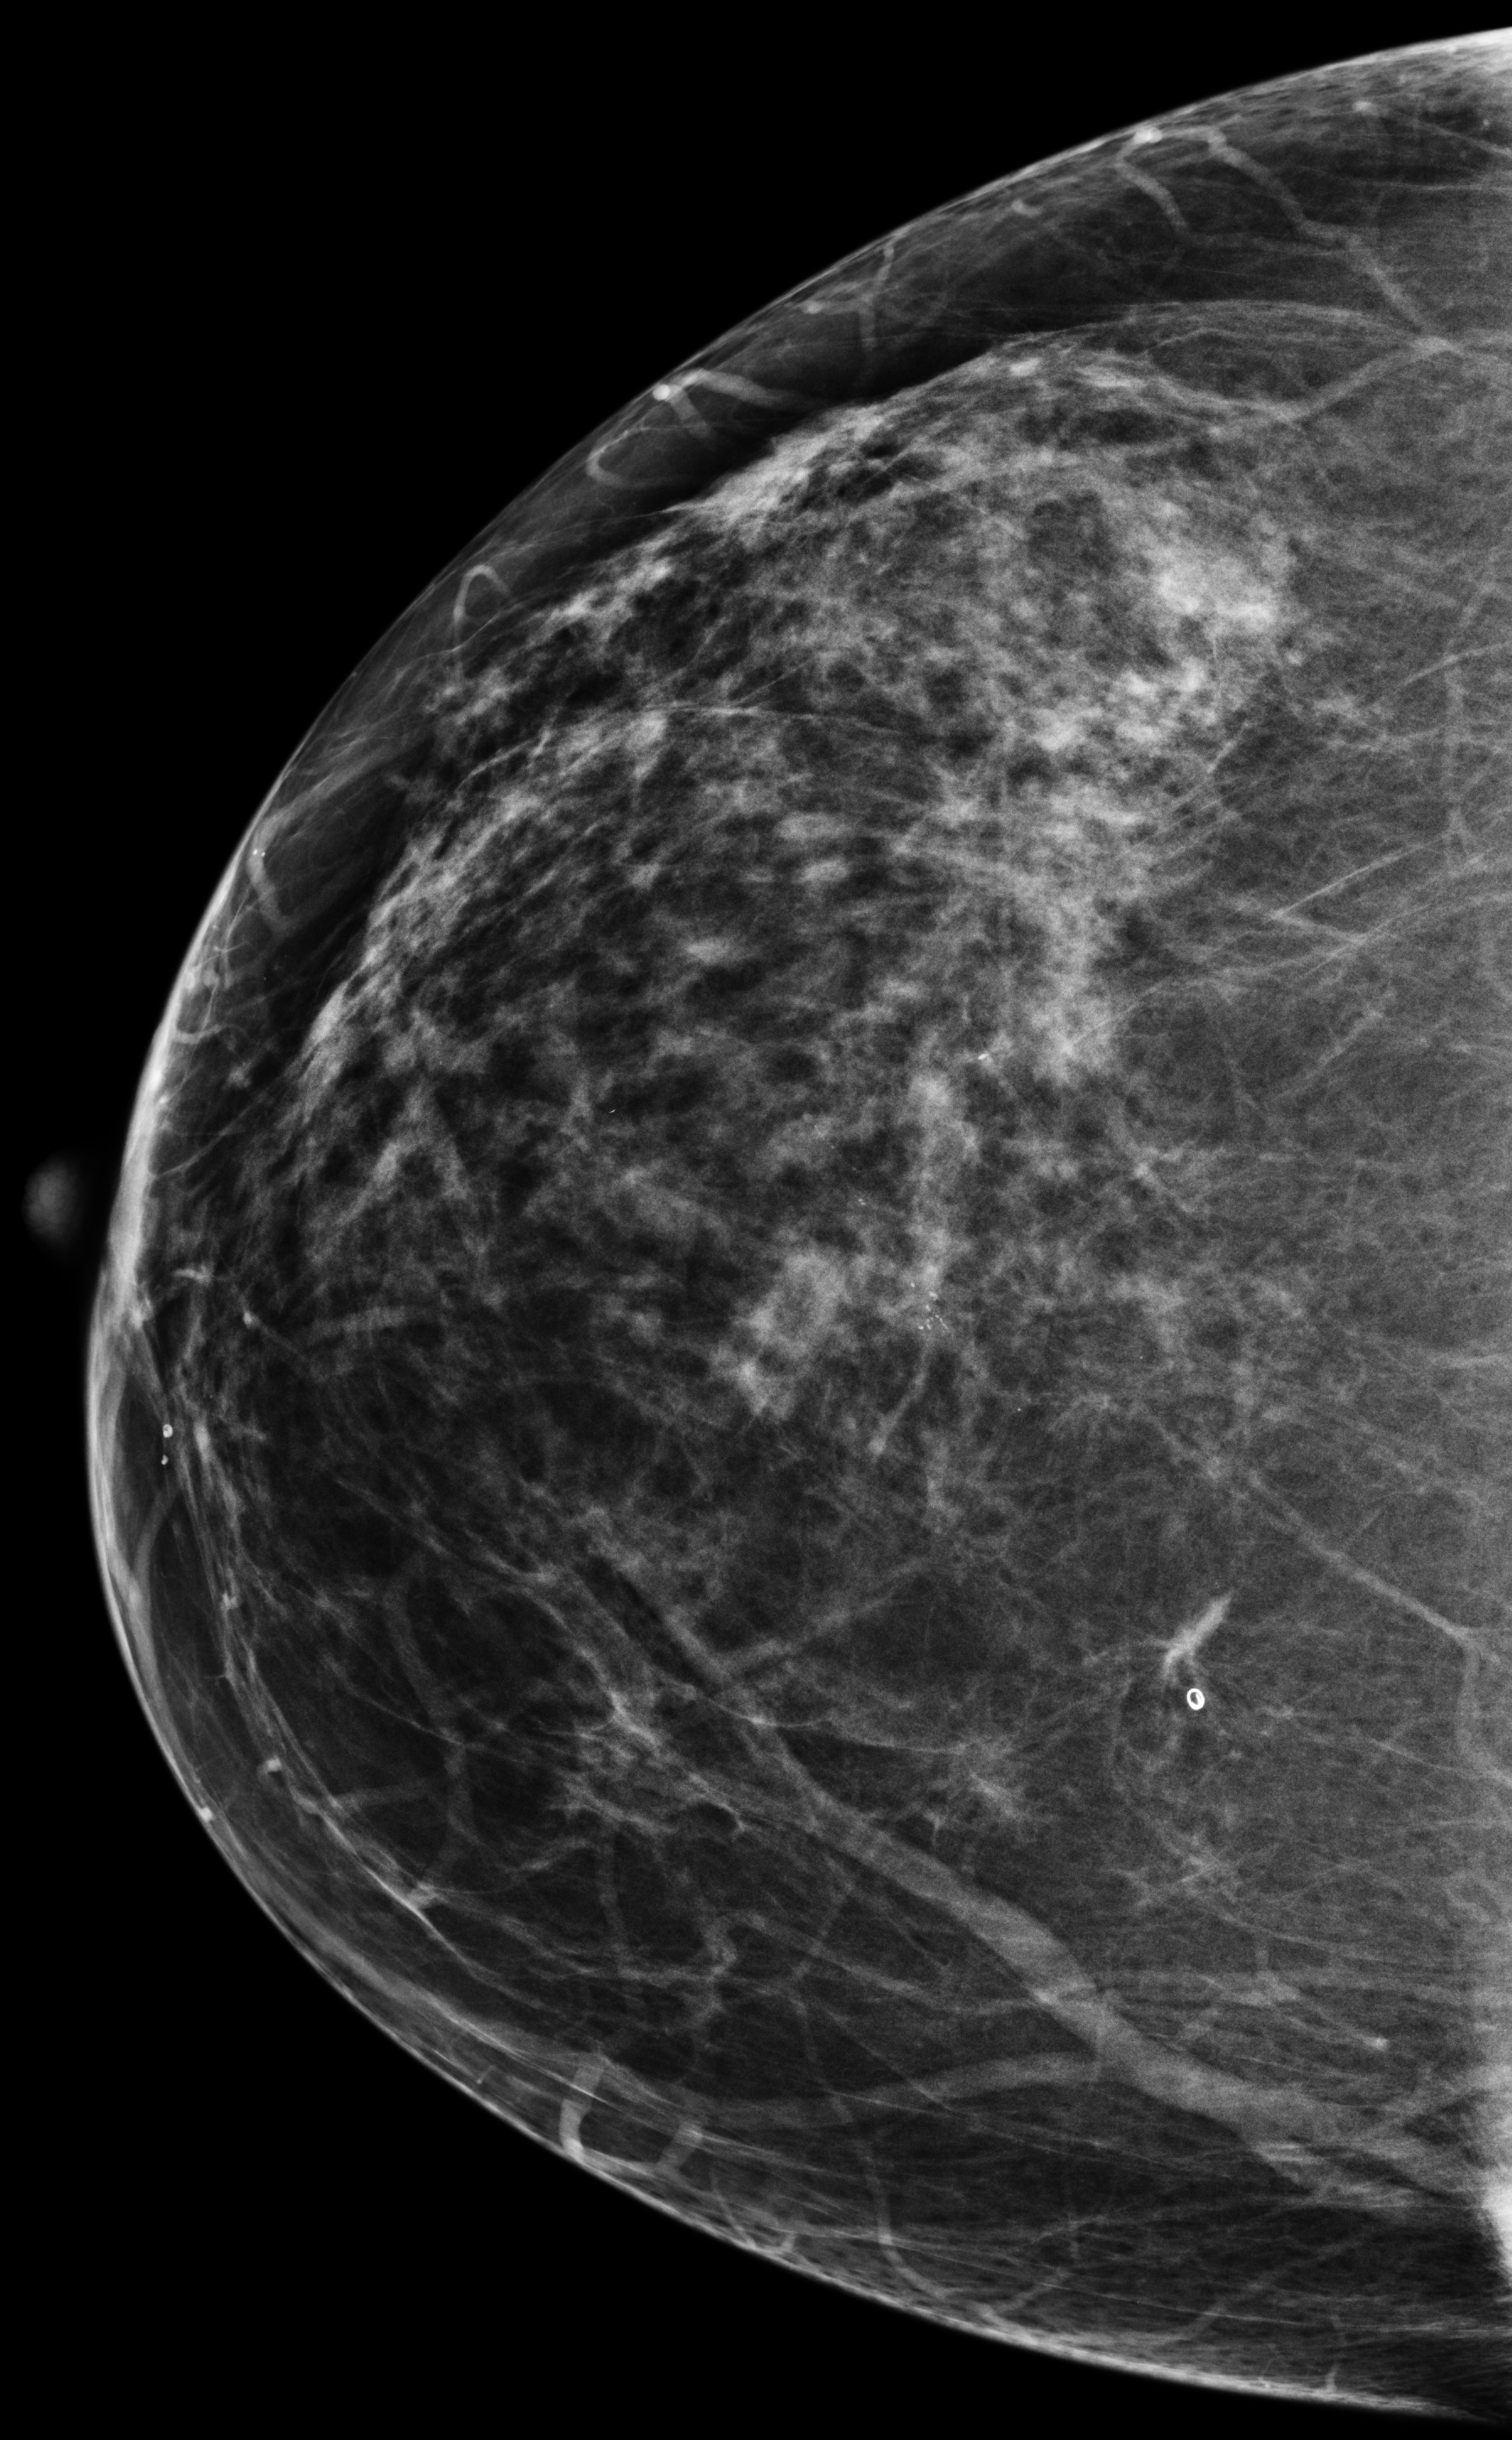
Digital mammography, right breast, CC projection.
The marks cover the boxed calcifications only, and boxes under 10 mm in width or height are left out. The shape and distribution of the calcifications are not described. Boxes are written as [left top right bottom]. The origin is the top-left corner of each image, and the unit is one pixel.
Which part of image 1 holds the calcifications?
Microcalcifications are marked in image 1 (one box): [792 1109 959 1342].
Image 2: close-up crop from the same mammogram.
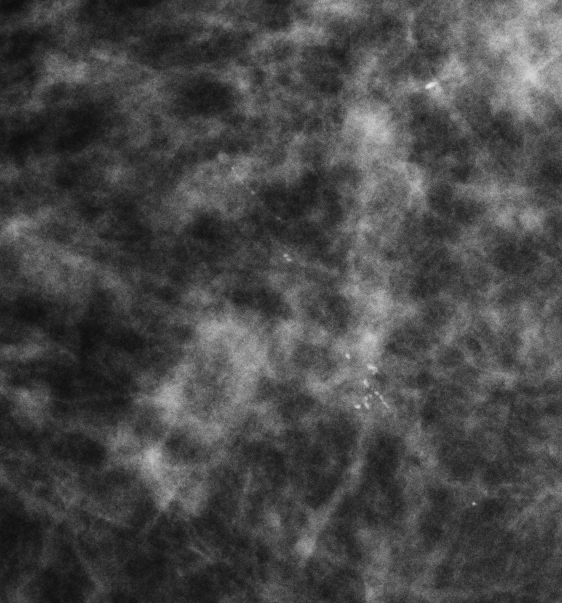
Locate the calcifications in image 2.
In image 2, one box marks microcalcifications, at [205 147 403 424].